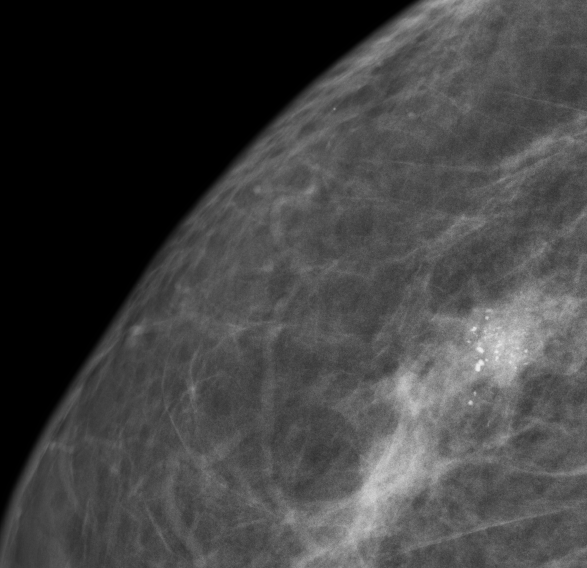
This image is cropped from a mammogram.
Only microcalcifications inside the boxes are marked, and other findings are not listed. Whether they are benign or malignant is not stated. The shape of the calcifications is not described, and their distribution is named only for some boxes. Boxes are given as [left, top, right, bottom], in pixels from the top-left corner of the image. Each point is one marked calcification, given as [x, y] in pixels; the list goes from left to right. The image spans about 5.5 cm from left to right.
Marked: a microcalcification cluster, at [442, 279, 551, 421].
The box measures about 10 x 13 mm (width x height).
The radiologists marked 19 calcifications individually, at [468, 341], [470, 402], [474, 328], [474, 393], [478, 367], [480, 349], [485, 331], [487, 317], [487, 360], [489, 310], [496, 351], [496, 358], [499, 327], [499, 344], [510, 362], [514, 368], [517, 348], [526, 351], [526, 363].